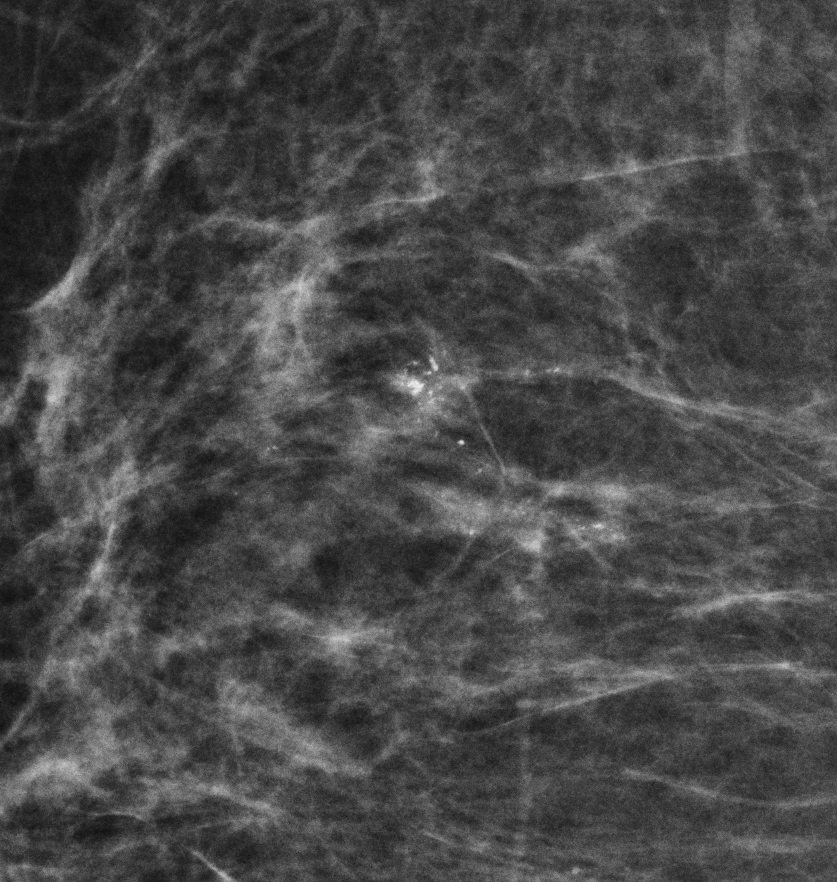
Part of a mammogram, cropped from the full view.
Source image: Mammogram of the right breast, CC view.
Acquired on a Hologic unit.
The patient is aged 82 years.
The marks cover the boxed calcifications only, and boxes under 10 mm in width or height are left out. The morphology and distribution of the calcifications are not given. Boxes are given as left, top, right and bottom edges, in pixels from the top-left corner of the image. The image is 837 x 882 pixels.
{"finding": "microcalcifications", "boxes": [{"left": 372, "top": 355, "right": 635, "bottom": 562}]}